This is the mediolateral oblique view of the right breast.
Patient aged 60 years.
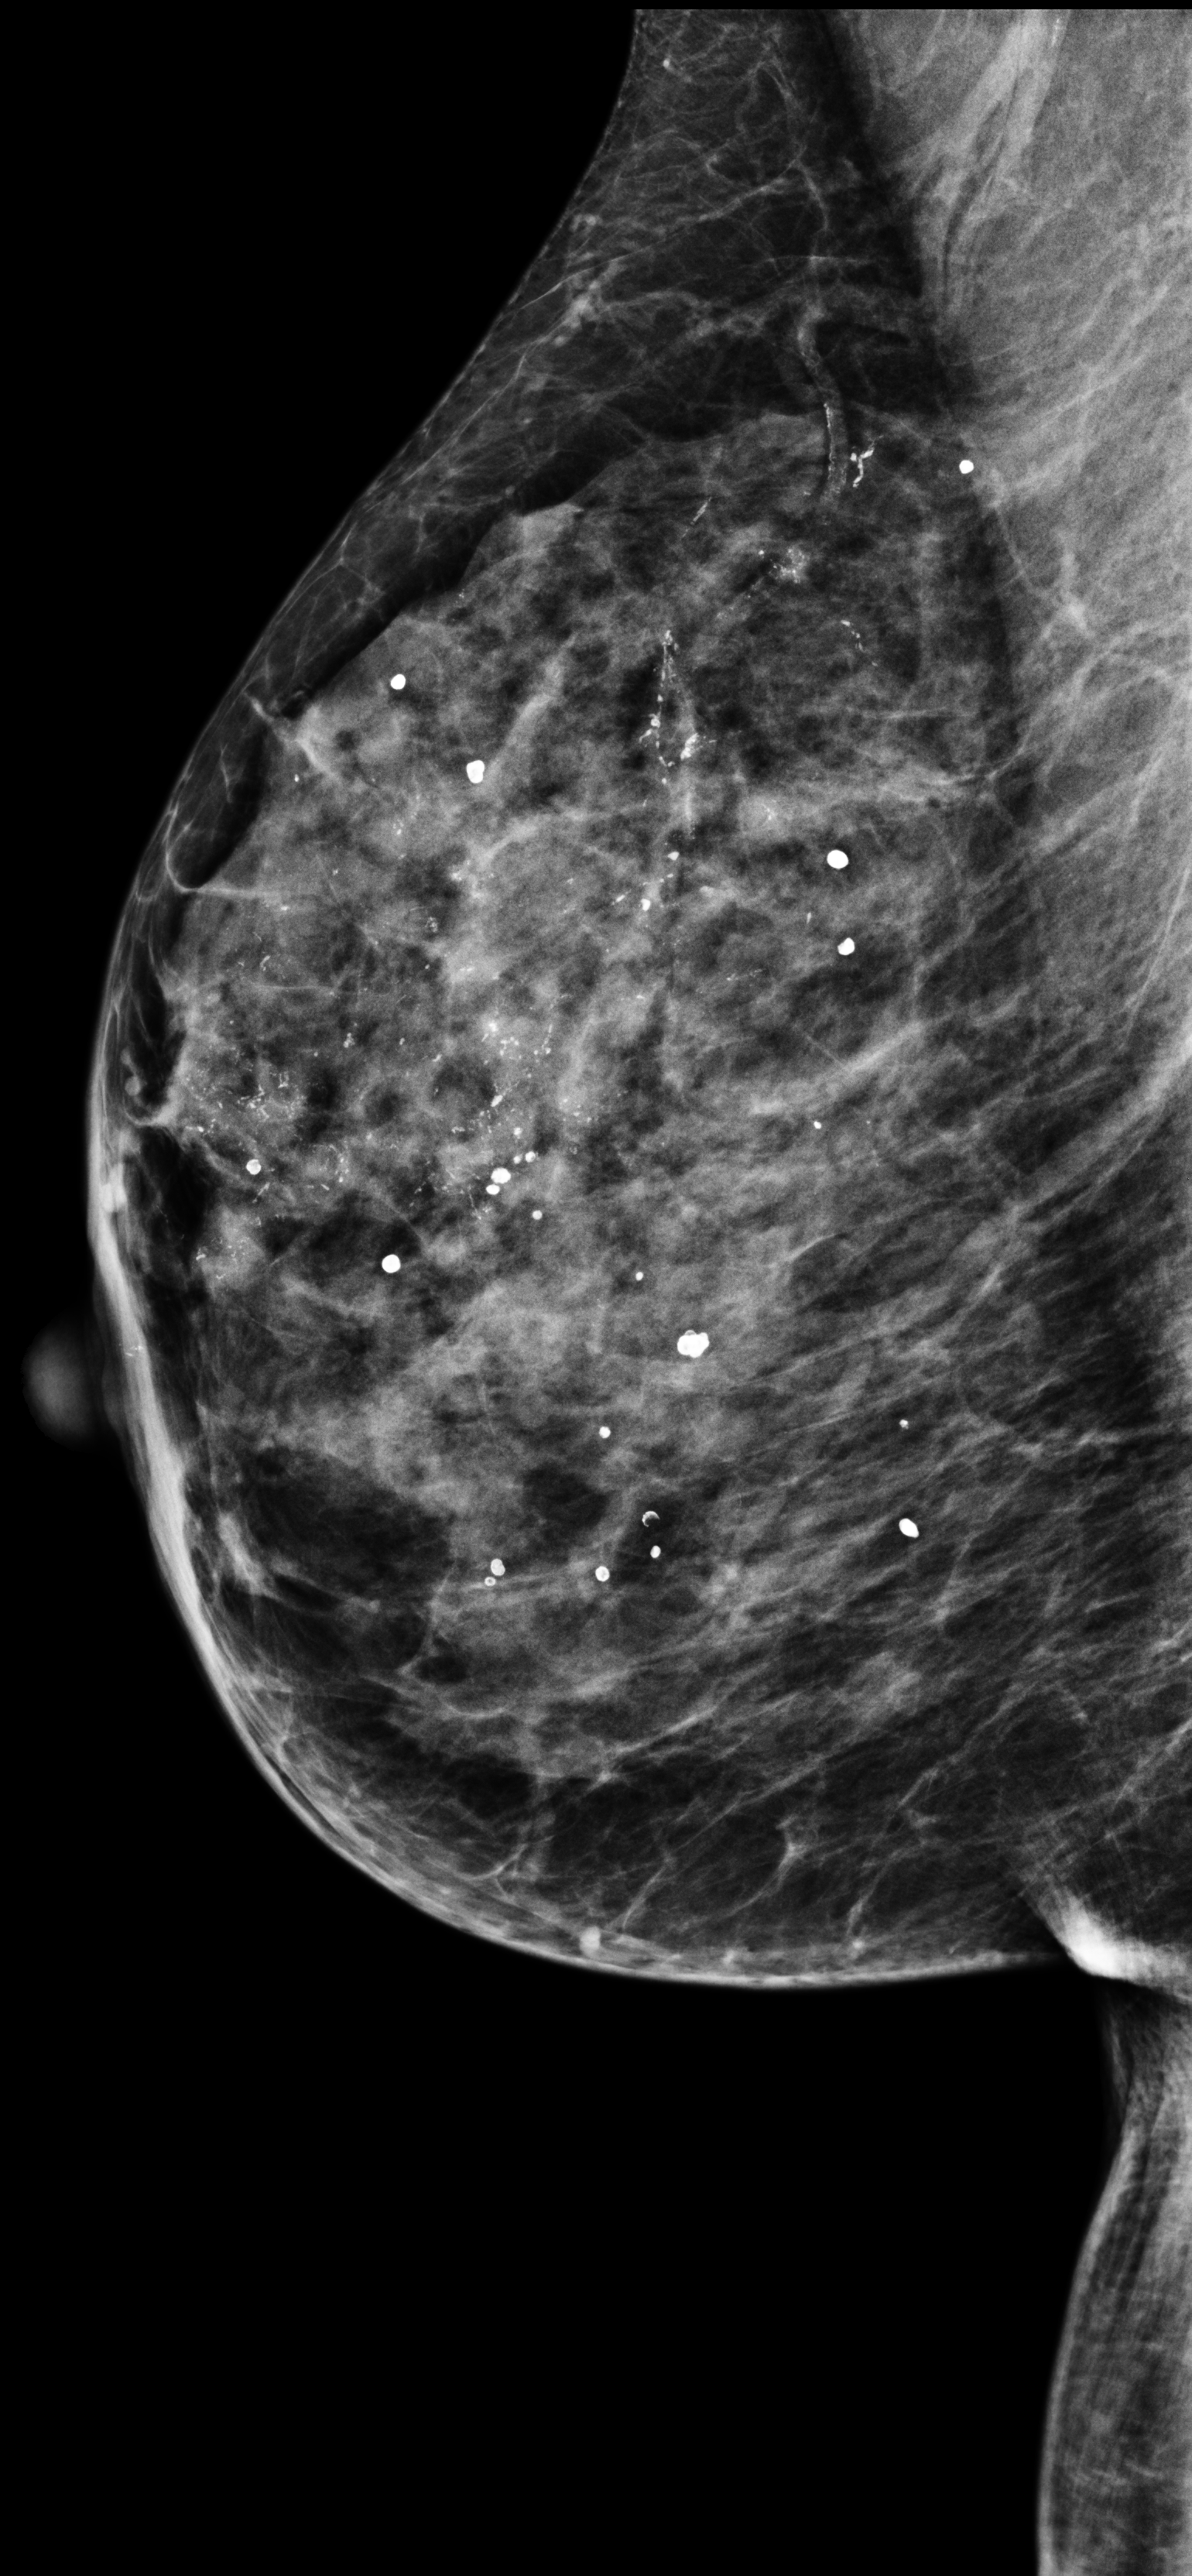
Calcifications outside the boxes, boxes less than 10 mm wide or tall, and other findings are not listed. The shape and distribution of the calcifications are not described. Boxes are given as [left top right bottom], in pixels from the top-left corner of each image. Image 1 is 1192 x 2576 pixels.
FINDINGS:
Microcalcifications are marked in image 1 (one box): [101 439 888 1372].
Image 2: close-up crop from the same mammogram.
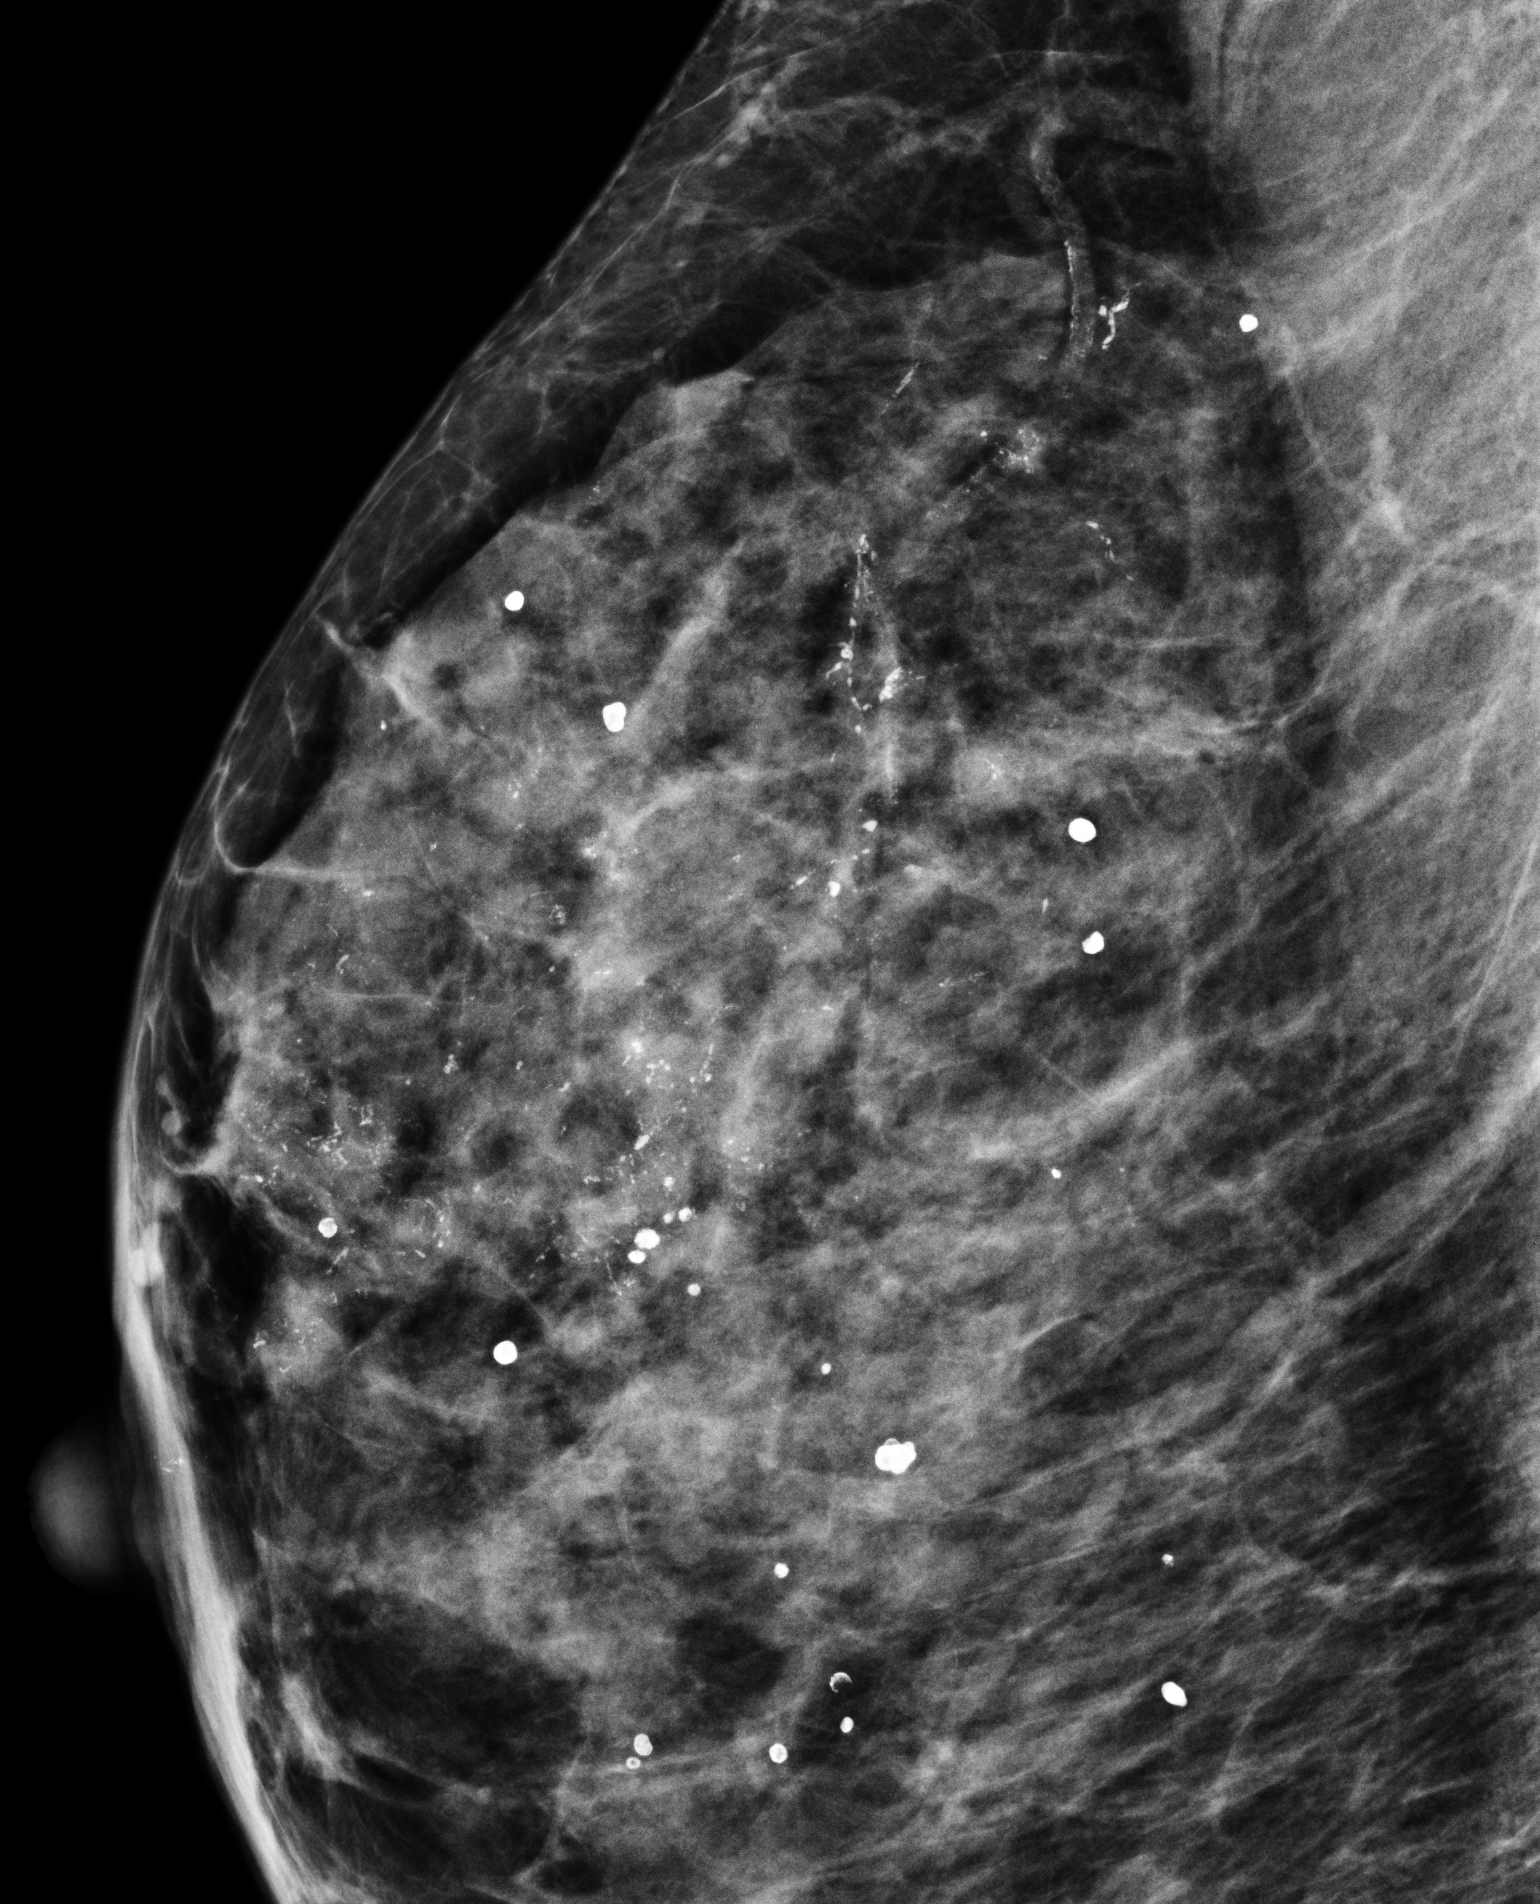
The marked calcifications lie within [130 287 1147 1492] in image 2.